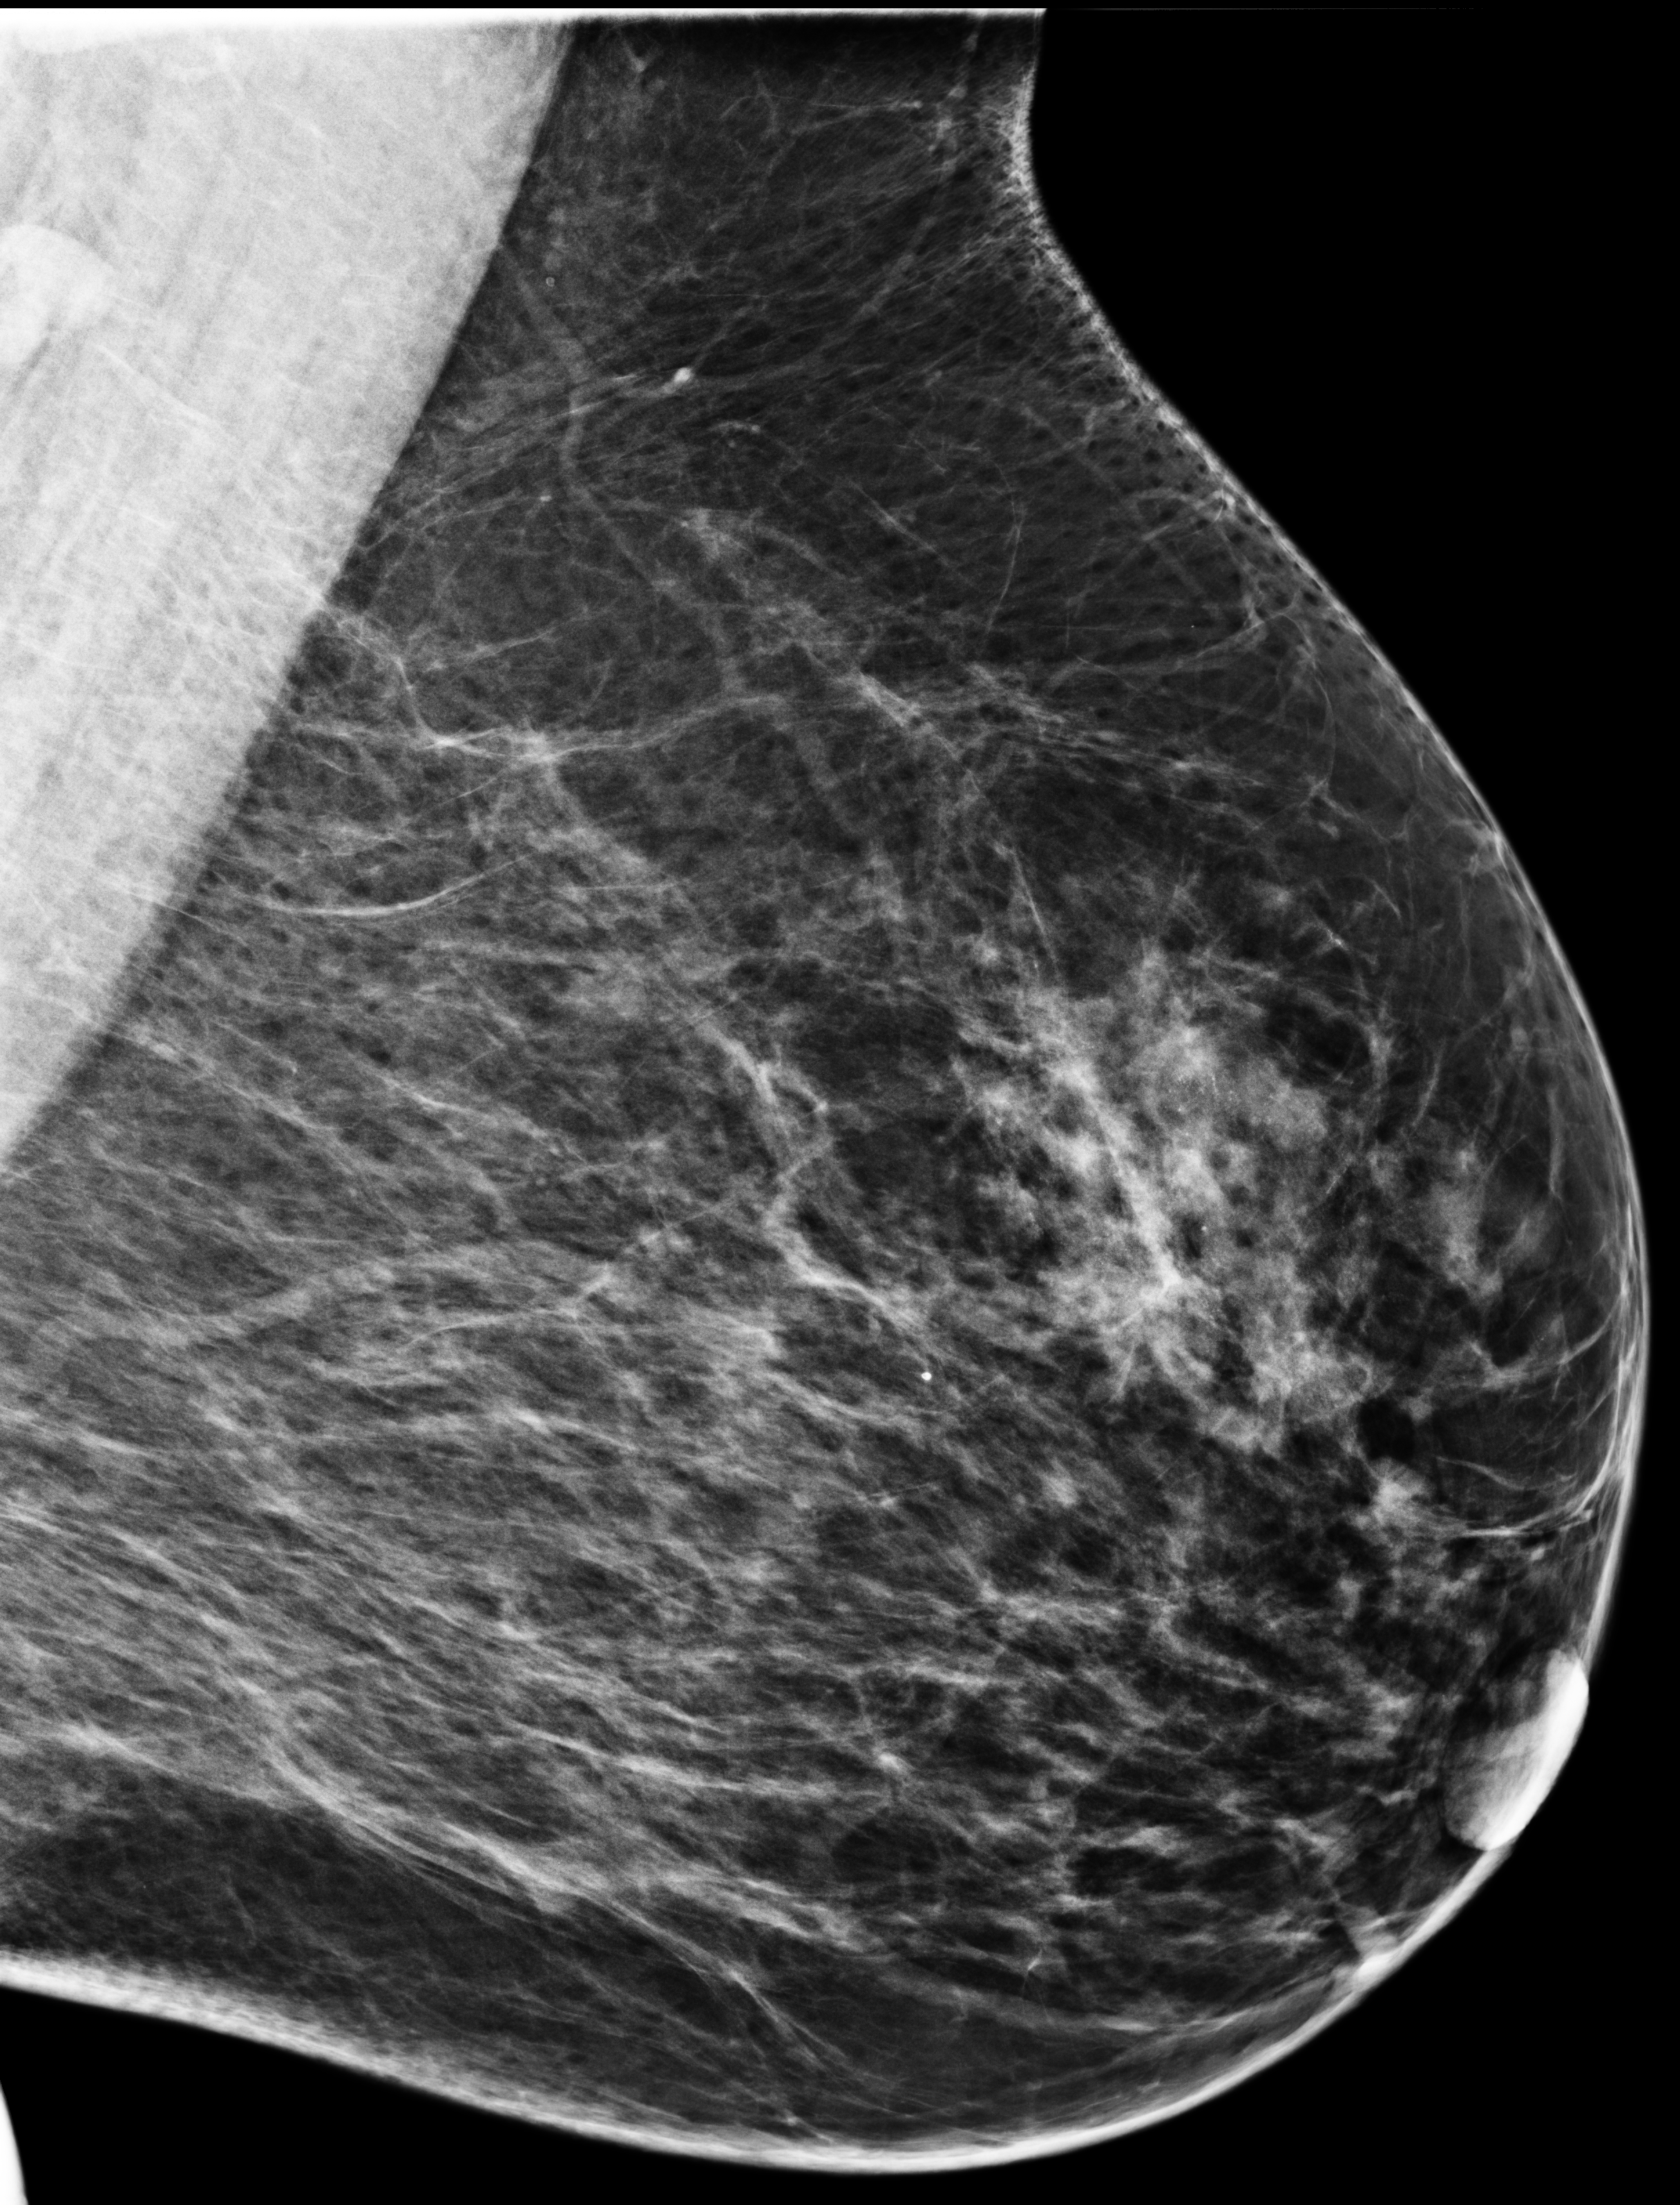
This is the mediolateral oblique view of the left breast.
The image comes from a Hologic system.
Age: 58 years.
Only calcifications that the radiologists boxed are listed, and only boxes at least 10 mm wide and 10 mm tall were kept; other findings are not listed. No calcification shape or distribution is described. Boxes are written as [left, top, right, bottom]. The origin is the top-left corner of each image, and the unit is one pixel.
In image 1, one box marks microcalcifications, at [996, 1000, 1313, 1364].
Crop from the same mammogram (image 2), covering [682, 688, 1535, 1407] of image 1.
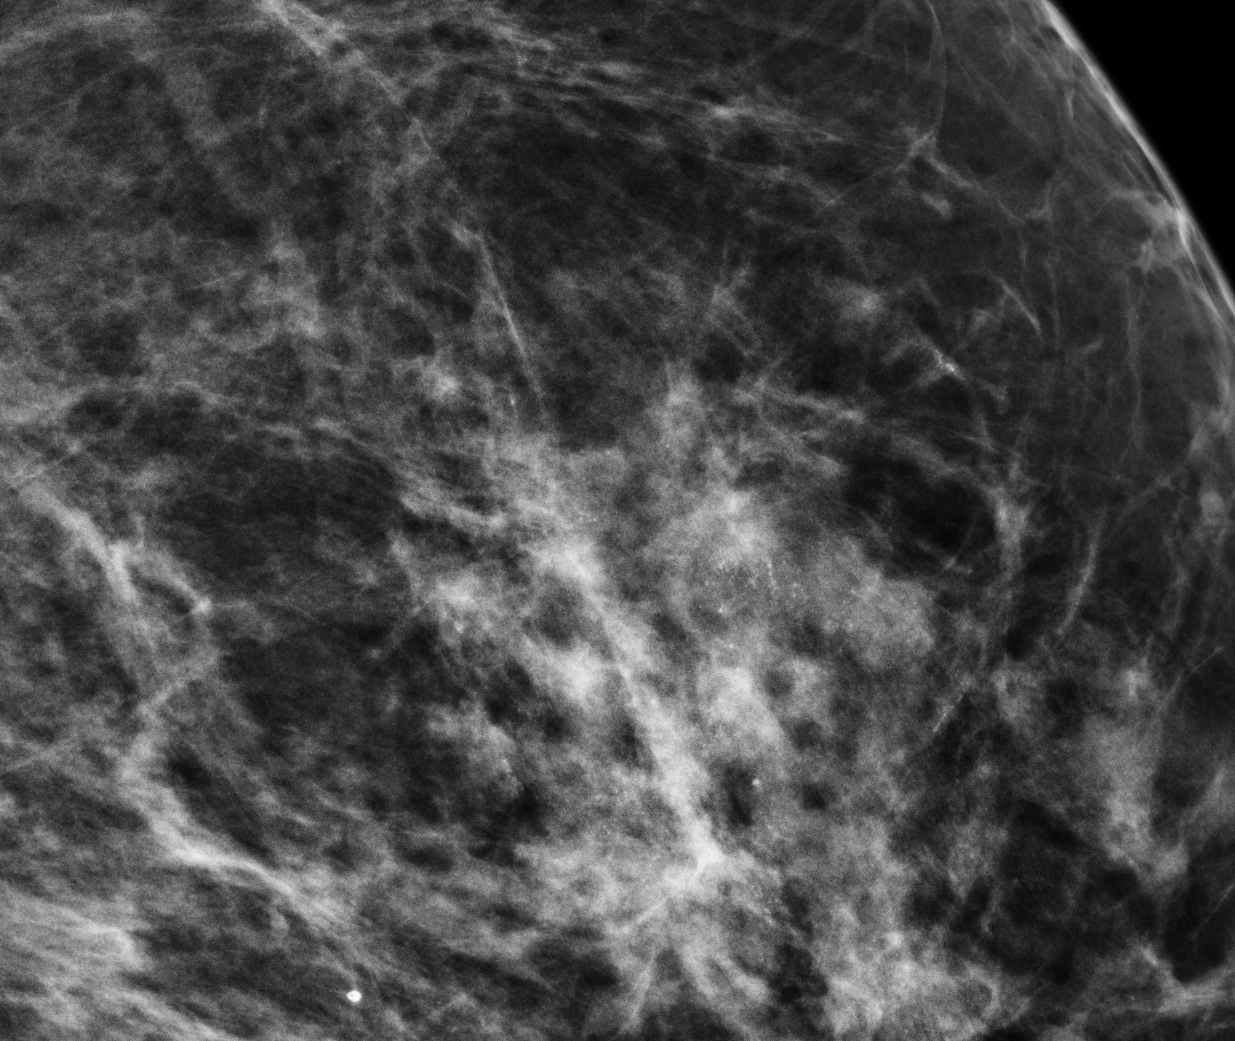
In image 2, the box around the marked calcifications lies at [455, 452, 914, 979].